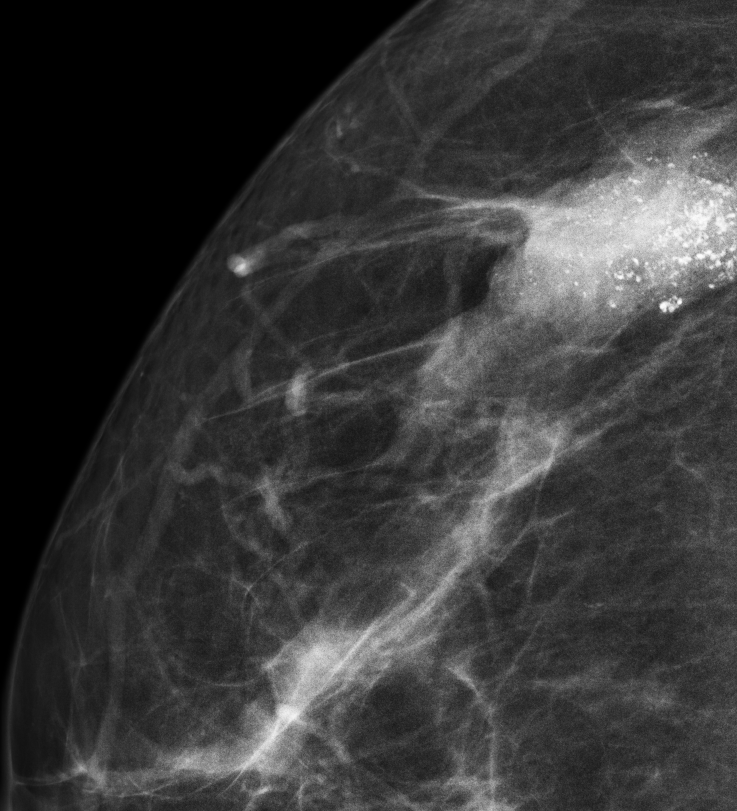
Part of a mammogram, cropped from the full view.
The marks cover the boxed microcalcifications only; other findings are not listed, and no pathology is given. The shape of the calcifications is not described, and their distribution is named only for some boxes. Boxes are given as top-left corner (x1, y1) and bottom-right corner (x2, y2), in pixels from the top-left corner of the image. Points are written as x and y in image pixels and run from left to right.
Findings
Microcalcifications are marked (one box): {"x1": 476, "y1": 129, "x2": 735, "y2": 328}.
64 individual microcalcifications are marked: {"x": 521, "y": 293}, {"x": 530, "y": 271}, {"x": 530, "y": 280}, {"x": 533, "y": 206}, {"x": 535, "y": 284}, {"x": 567, "y": 271}, {"x": 568, "y": 217}, {"x": 576, "y": 283}, {"x": 581, "y": 254}, {"x": 584, "y": 293}, {"x": 589, "y": 215}, {"x": 602, "y": 197}, {"x": 606, "y": 272}, {"x": 610, "y": 262}, {"x": 611, "y": 198}, {"x": 613, "y": 305}, {"x": 618, "y": 288}, {"x": 620, "y": 277}, {"x": 621, "y": 255}, {"x": 623, "y": 226}, {"x": 625, "y": 217}, {"x": 625, "y": 246}, {"x": 629, "y": 275}, {"x": 635, "y": 181}, {"x": 635, "y": 260}, {"x": 638, "y": 279}, {"x": 639, "y": 200}, {"x": 643, "y": 209}, {"x": 646, "y": 263}, {"x": 648, "y": 159}, {"x": 660, "y": 236}, {"x": 663, "y": 268}, {"x": 663, "y": 305}, {"x": 668, "y": 182}, {"x": 670, "y": 165}, {"x": 672, "y": 308}, {"x": 673, "y": 258}, {"x": 675, "y": 284}, {"x": 675, "y": 297}, {"x": 676, "y": 234}, {"x": 679, "y": 302}, {"x": 681, "y": 260}, {"x": 685, "y": 244}, {"x": 686, "y": 212}, {"x": 687, "y": 225}, {"x": 688, "y": 258}, {"x": 694, "y": 157}, {"x": 699, "y": 256}, {"x": 700, "y": 221}, {"x": 705, "y": 154}, {"x": 705, "y": 210}, {"x": 706, "y": 236}, {"x": 707, "y": 182}, {"x": 709, "y": 252}, {"x": 710, "y": 267}, {"x": 711, "y": 204}, {"x": 711, "y": 286}, {"x": 713, "y": 256}, {"x": 718, "y": 263}, {"x": 720, "y": 224}, {"x": 721, "y": 201}, {"x": 723, "y": 252}, {"x": 727, "y": 180}, {"x": 727, "y": 193}.